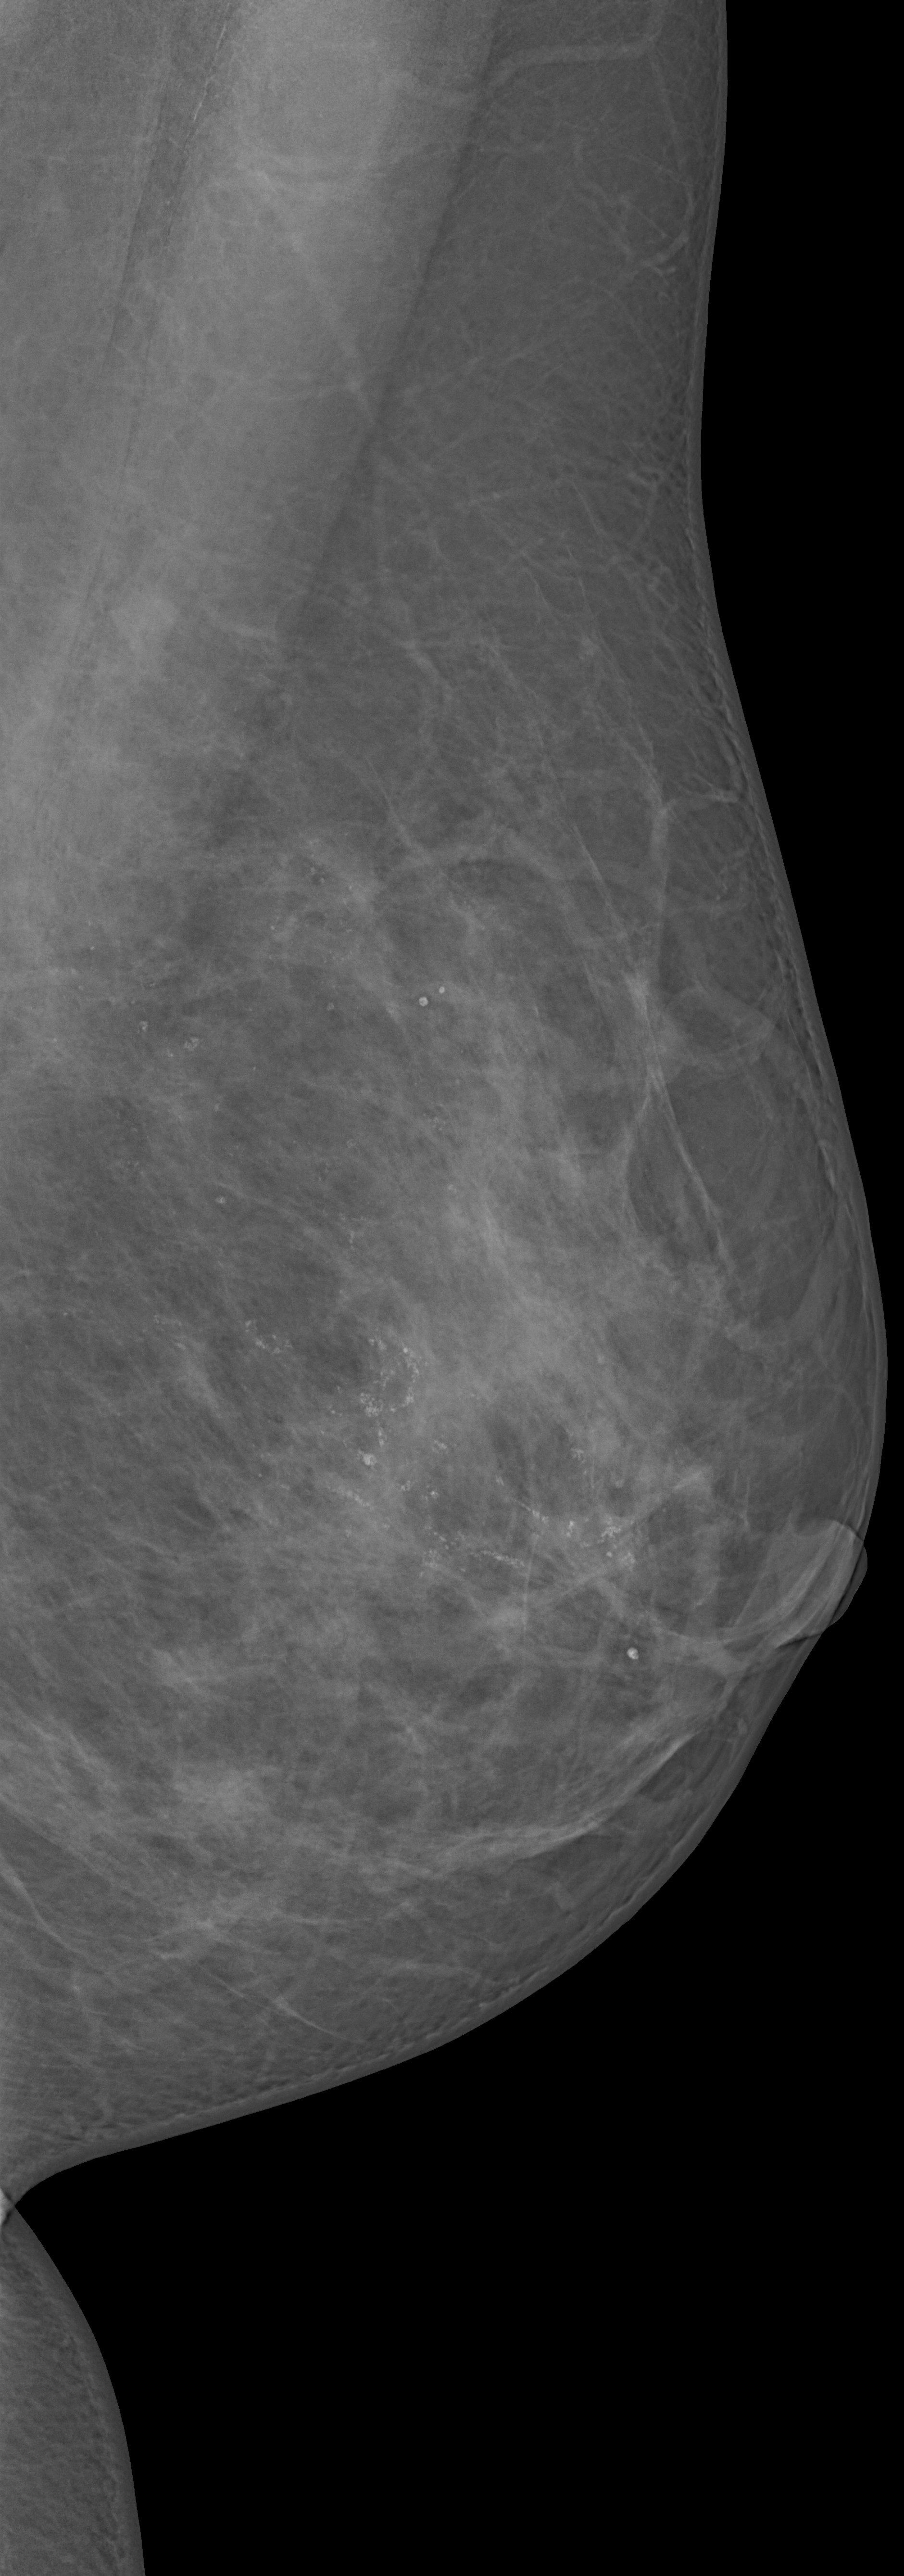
Left mediolateral oblique mammogram.
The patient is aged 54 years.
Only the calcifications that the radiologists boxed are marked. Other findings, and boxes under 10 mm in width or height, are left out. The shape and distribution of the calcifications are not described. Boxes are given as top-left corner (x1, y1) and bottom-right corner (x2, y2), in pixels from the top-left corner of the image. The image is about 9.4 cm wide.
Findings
In the image, one box marks microcalcifications, at (x1=92, y1=836, x2=712, y2=1655).
The box measures about 64 x 85 mm (width x height).